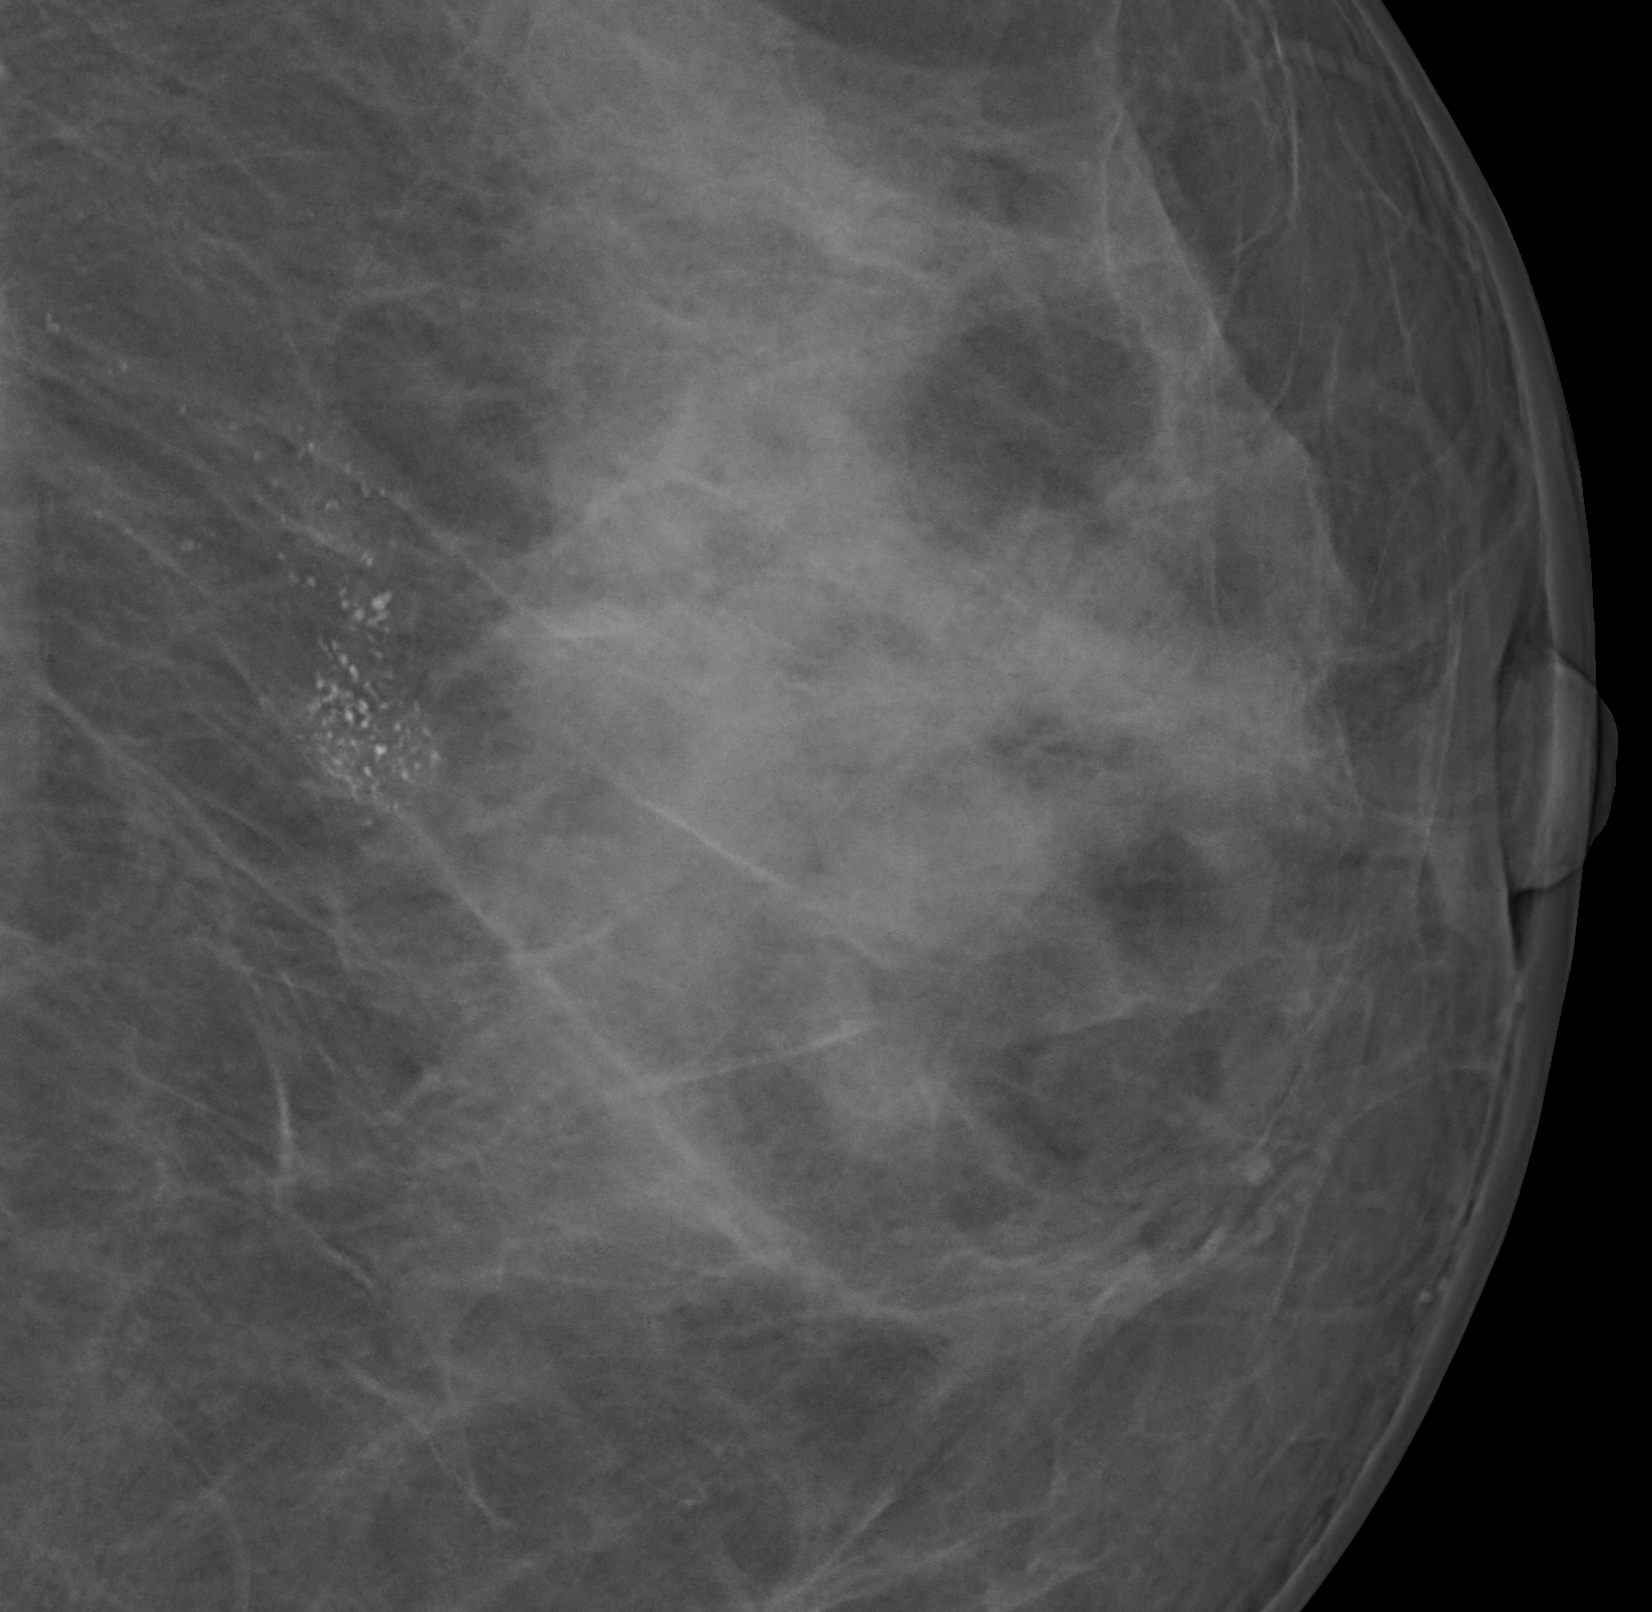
This image is cropped from a mammogram.
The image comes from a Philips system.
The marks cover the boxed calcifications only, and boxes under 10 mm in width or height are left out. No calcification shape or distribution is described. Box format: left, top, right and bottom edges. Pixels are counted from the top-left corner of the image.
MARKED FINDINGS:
Calcifications are marked (one box): {"left": 17, "top": 268, "right": 458, "bottom": 834}.